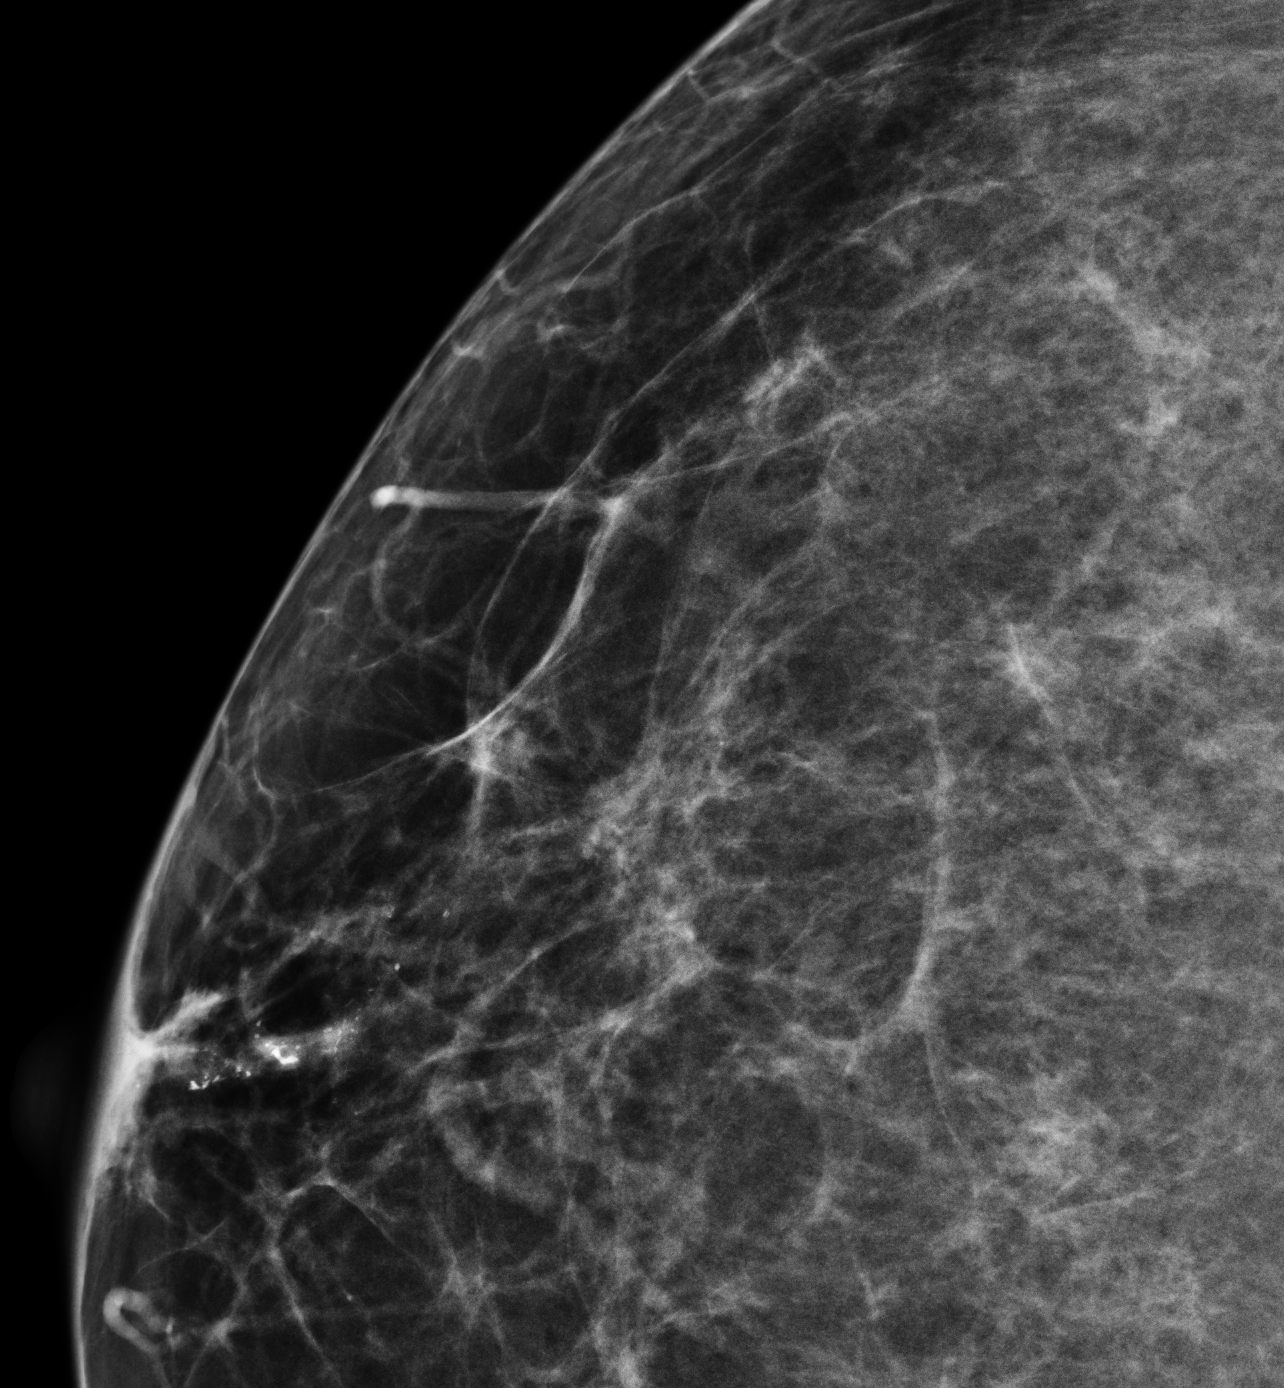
Close-up crop from a mammogram.
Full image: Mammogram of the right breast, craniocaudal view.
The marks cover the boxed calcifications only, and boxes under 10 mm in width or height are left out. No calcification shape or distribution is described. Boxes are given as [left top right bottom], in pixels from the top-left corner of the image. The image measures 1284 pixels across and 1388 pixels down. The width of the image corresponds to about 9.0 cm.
In the image, one box marks microcalcifications, at [137 877 498 1105].
Size of the box: about 25 x 16 mm (width x height).